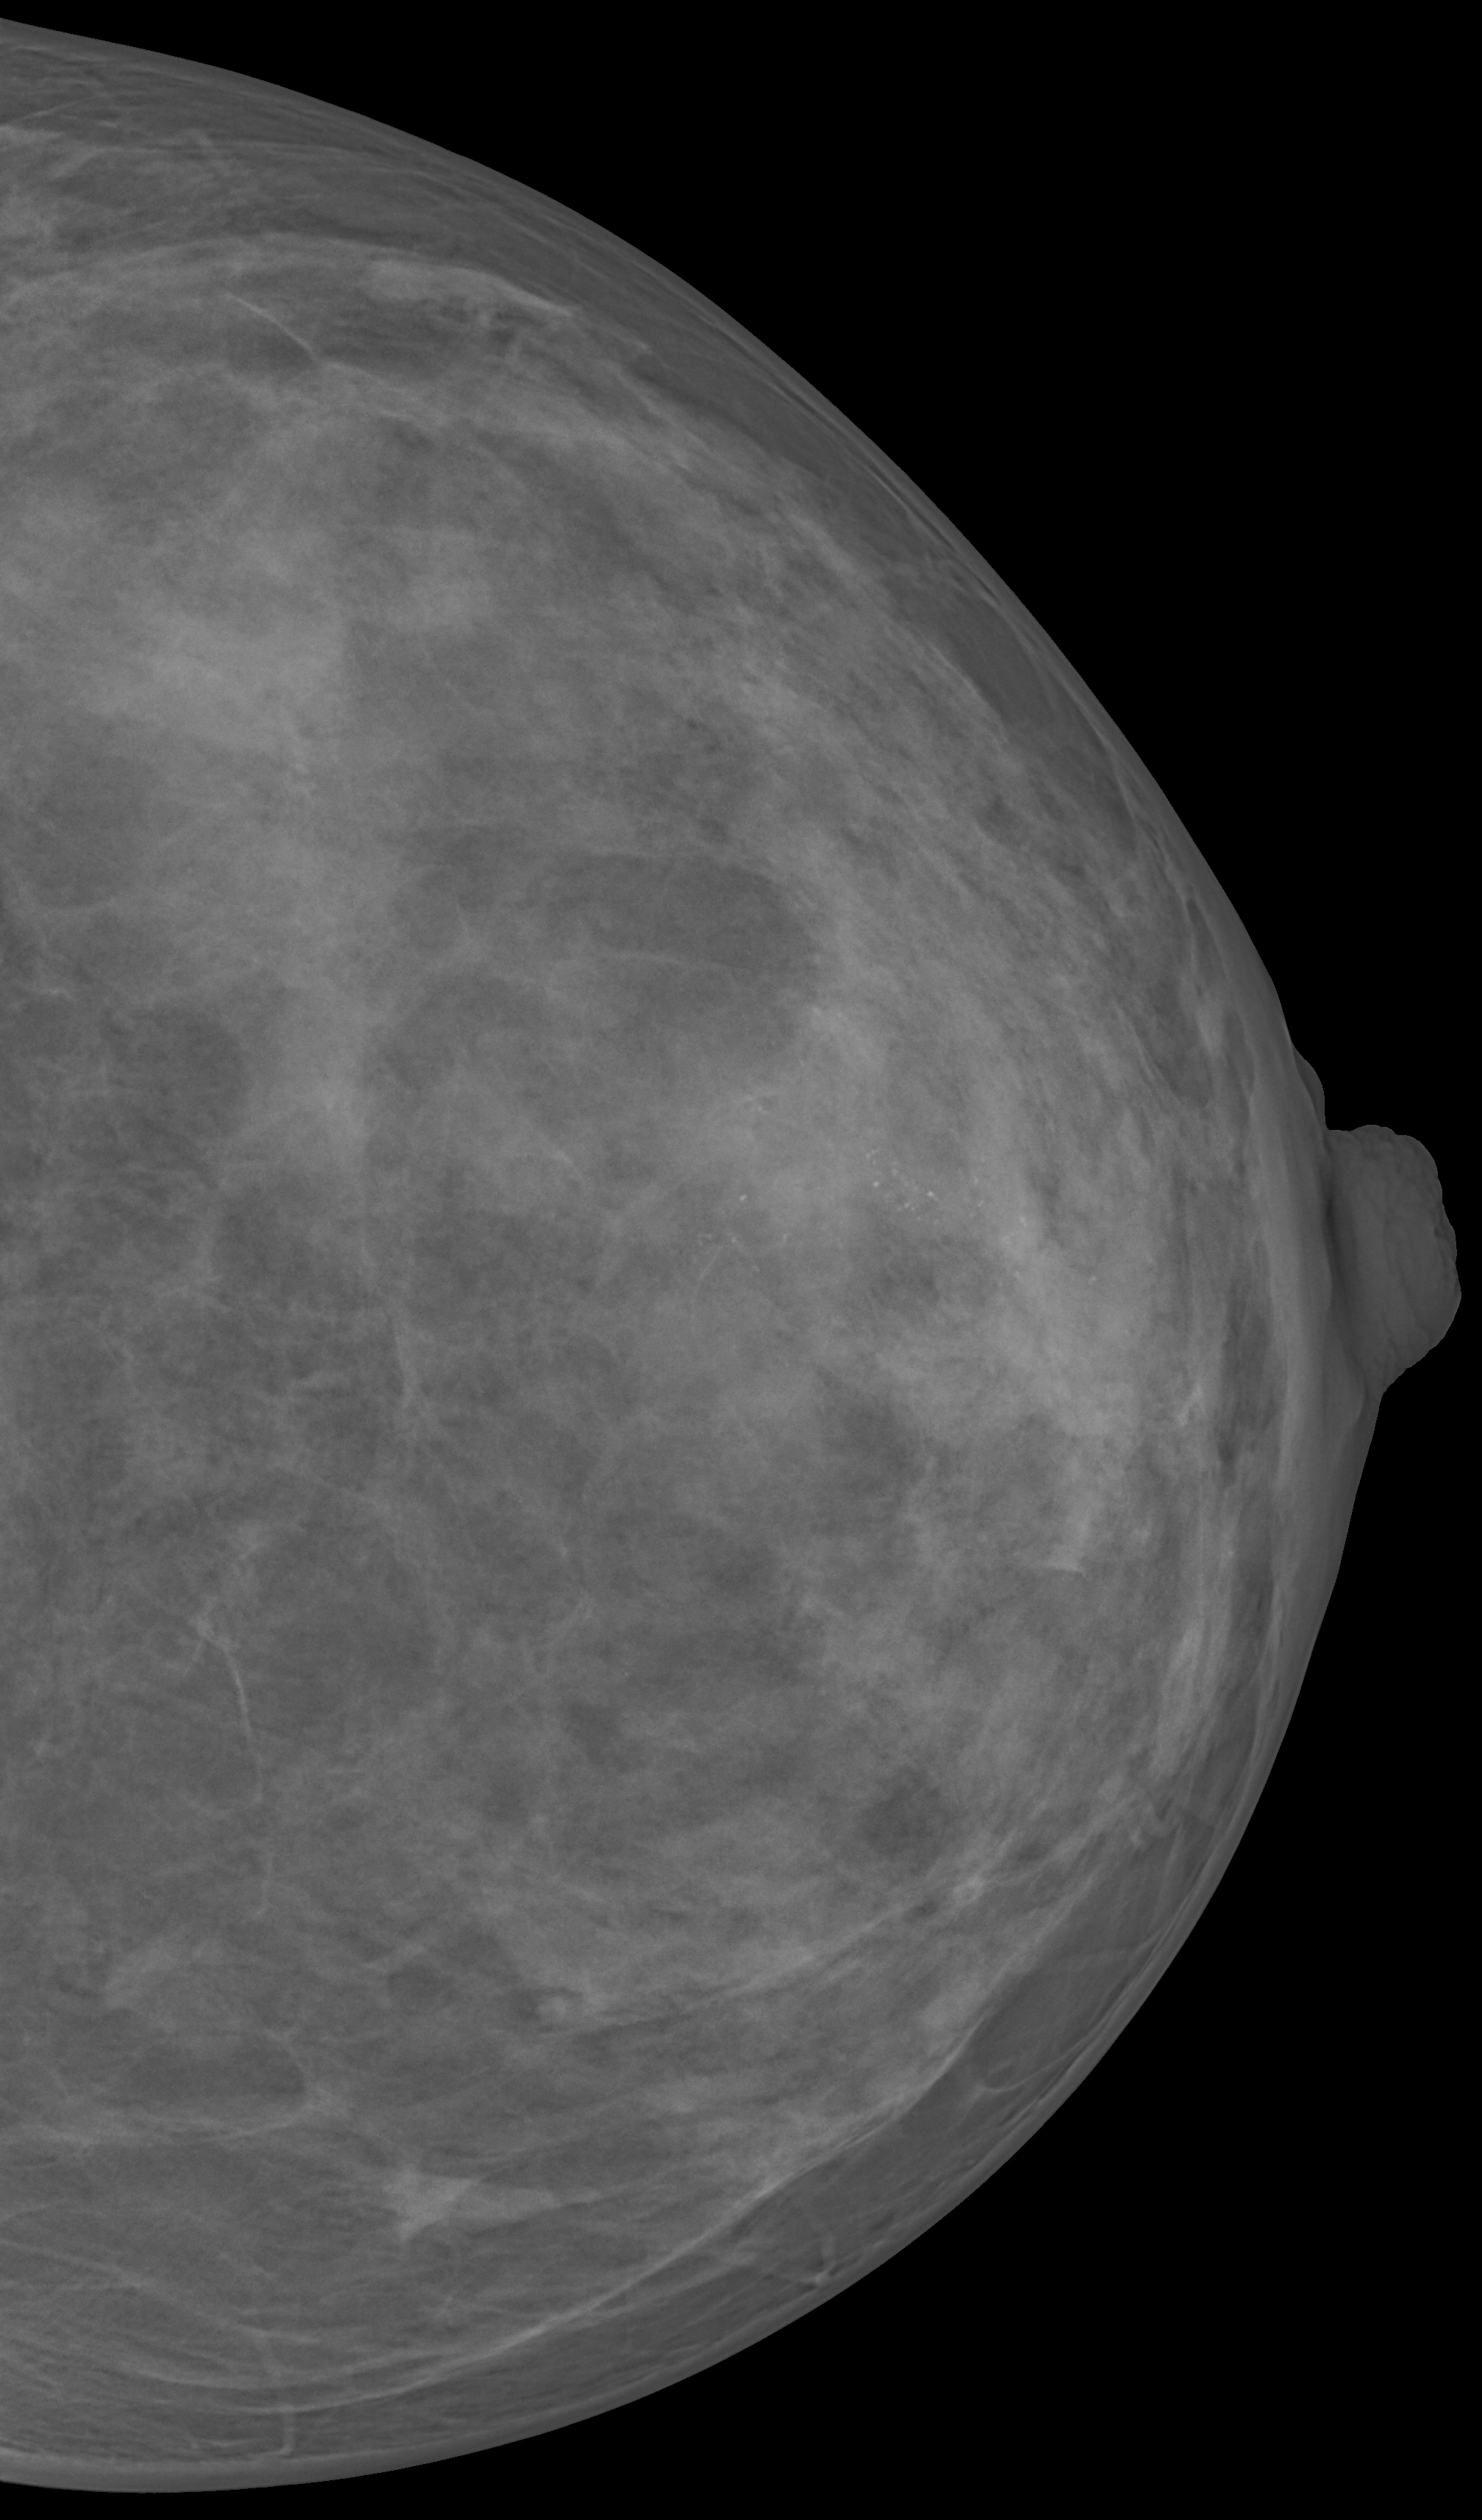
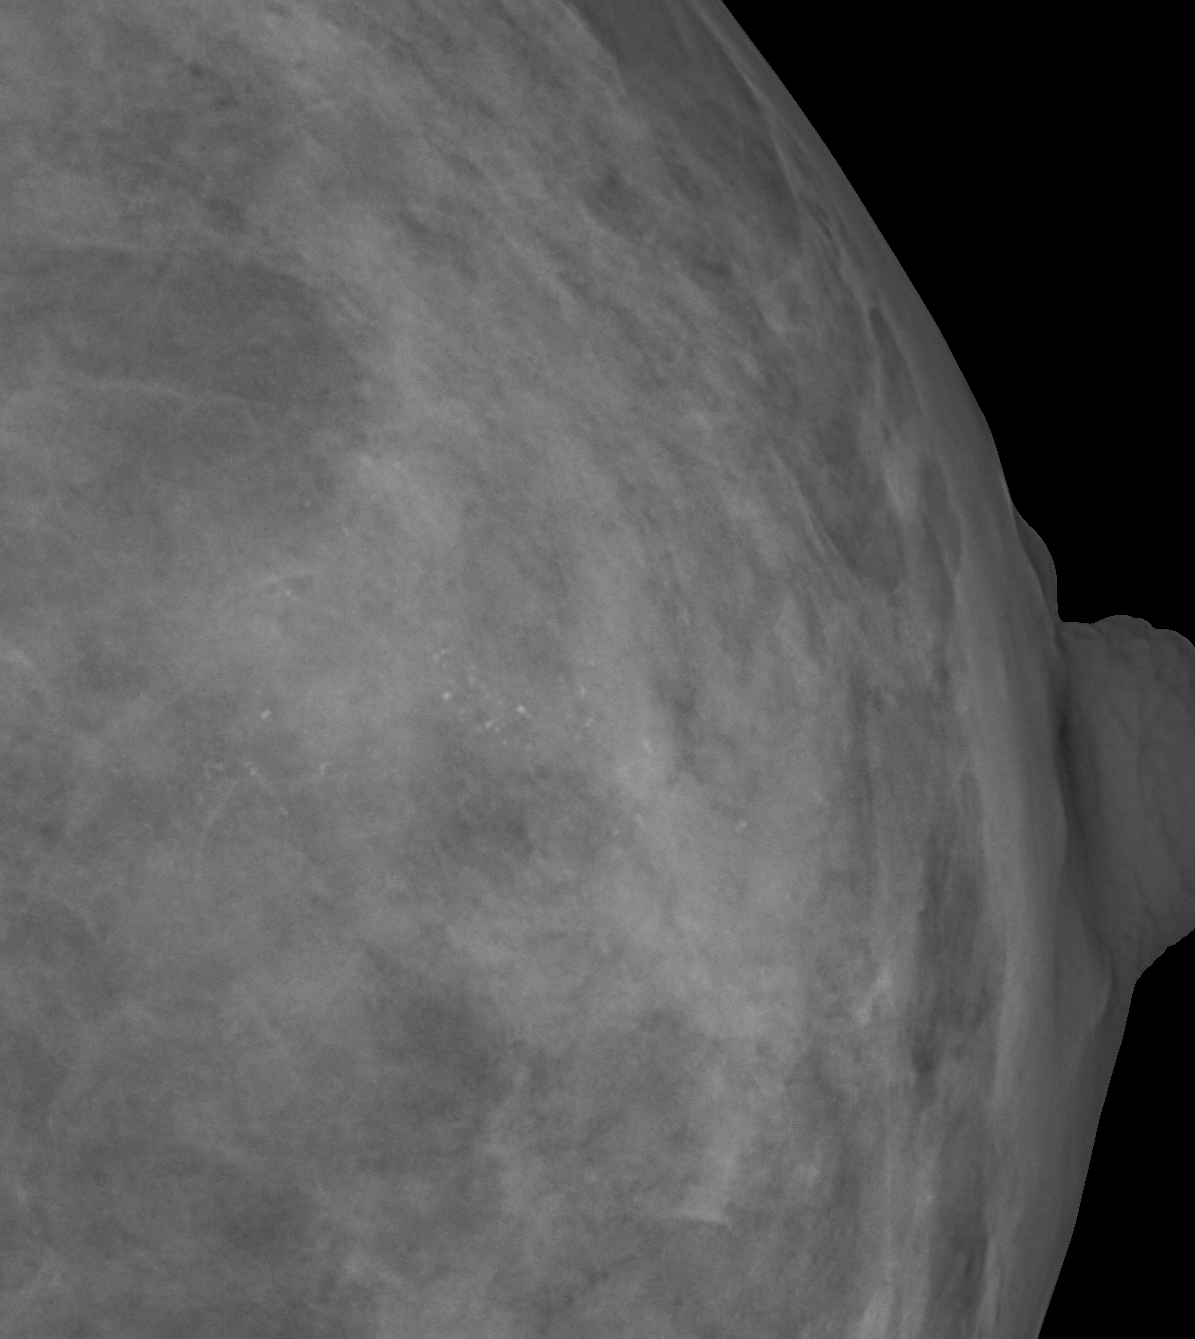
Examination: mammography. Left breast, craniocaudal view.
Acquired on a Philips unit.
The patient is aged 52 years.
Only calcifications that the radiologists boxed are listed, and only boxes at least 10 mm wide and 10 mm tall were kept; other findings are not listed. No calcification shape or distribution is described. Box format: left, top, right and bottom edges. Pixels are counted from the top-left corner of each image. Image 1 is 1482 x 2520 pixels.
In image 1, one box marks microcalcifications, at (left=653, top=1149, right=1124, bottom=1306).
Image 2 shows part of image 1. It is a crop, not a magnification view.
In image 2, the box around the marked calcifications lies at (left=143, top=648, right=784, bottom=861).